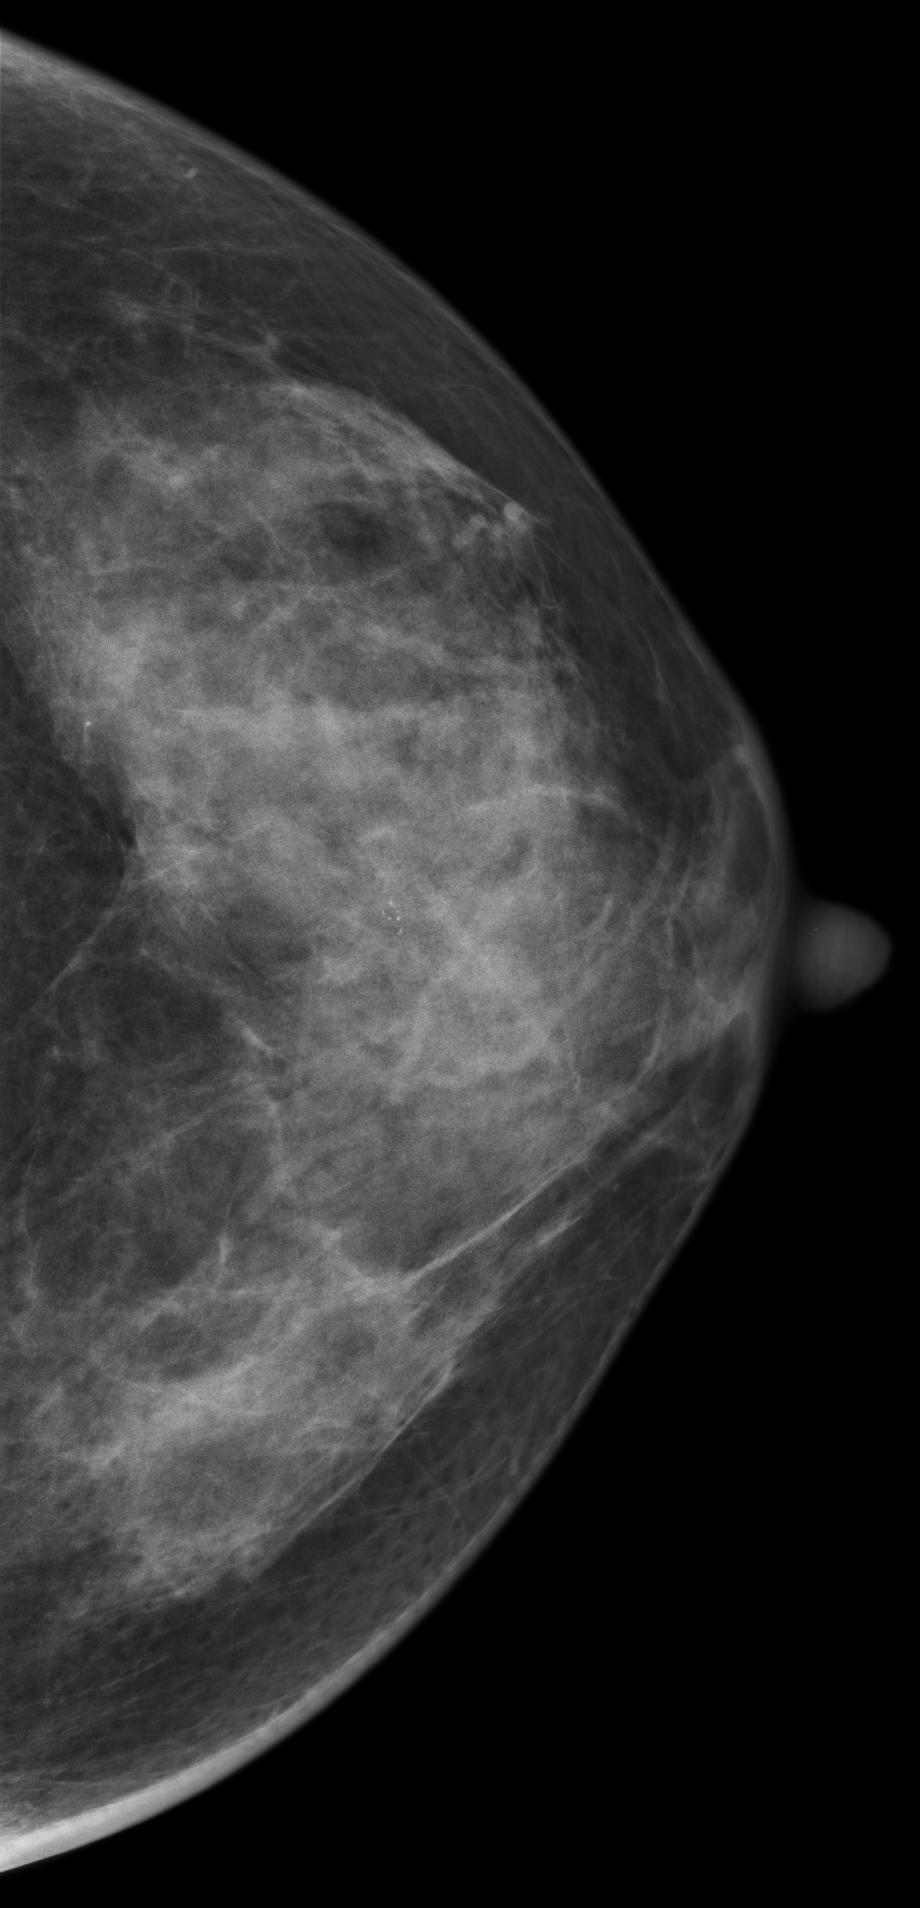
Craniocaudal view, left breast, digital mammogram.
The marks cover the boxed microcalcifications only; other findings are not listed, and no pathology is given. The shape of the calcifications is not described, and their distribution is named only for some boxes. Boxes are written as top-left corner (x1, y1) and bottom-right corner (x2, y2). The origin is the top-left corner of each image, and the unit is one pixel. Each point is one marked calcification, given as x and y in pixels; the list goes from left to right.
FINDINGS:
Marked in image 1: microcalcifications, at {"x1": 361, "y1": 881, "x2": 432, "y2": 951}.
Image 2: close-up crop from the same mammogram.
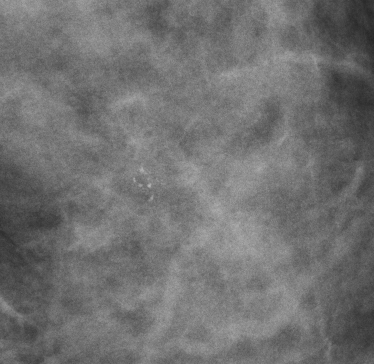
The marked calcifications lie within {"x1": 112, "y1": 148, "x2": 183, "y2": 218} in image 2.
The radiologists marked 5 calcifications individually in image 2, at {"x": 134, "y": 180}, {"x": 140, "y": 185}, {"x": 141, "y": 169}, {"x": 149, "y": 185}, {"x": 151, "y": 198}.